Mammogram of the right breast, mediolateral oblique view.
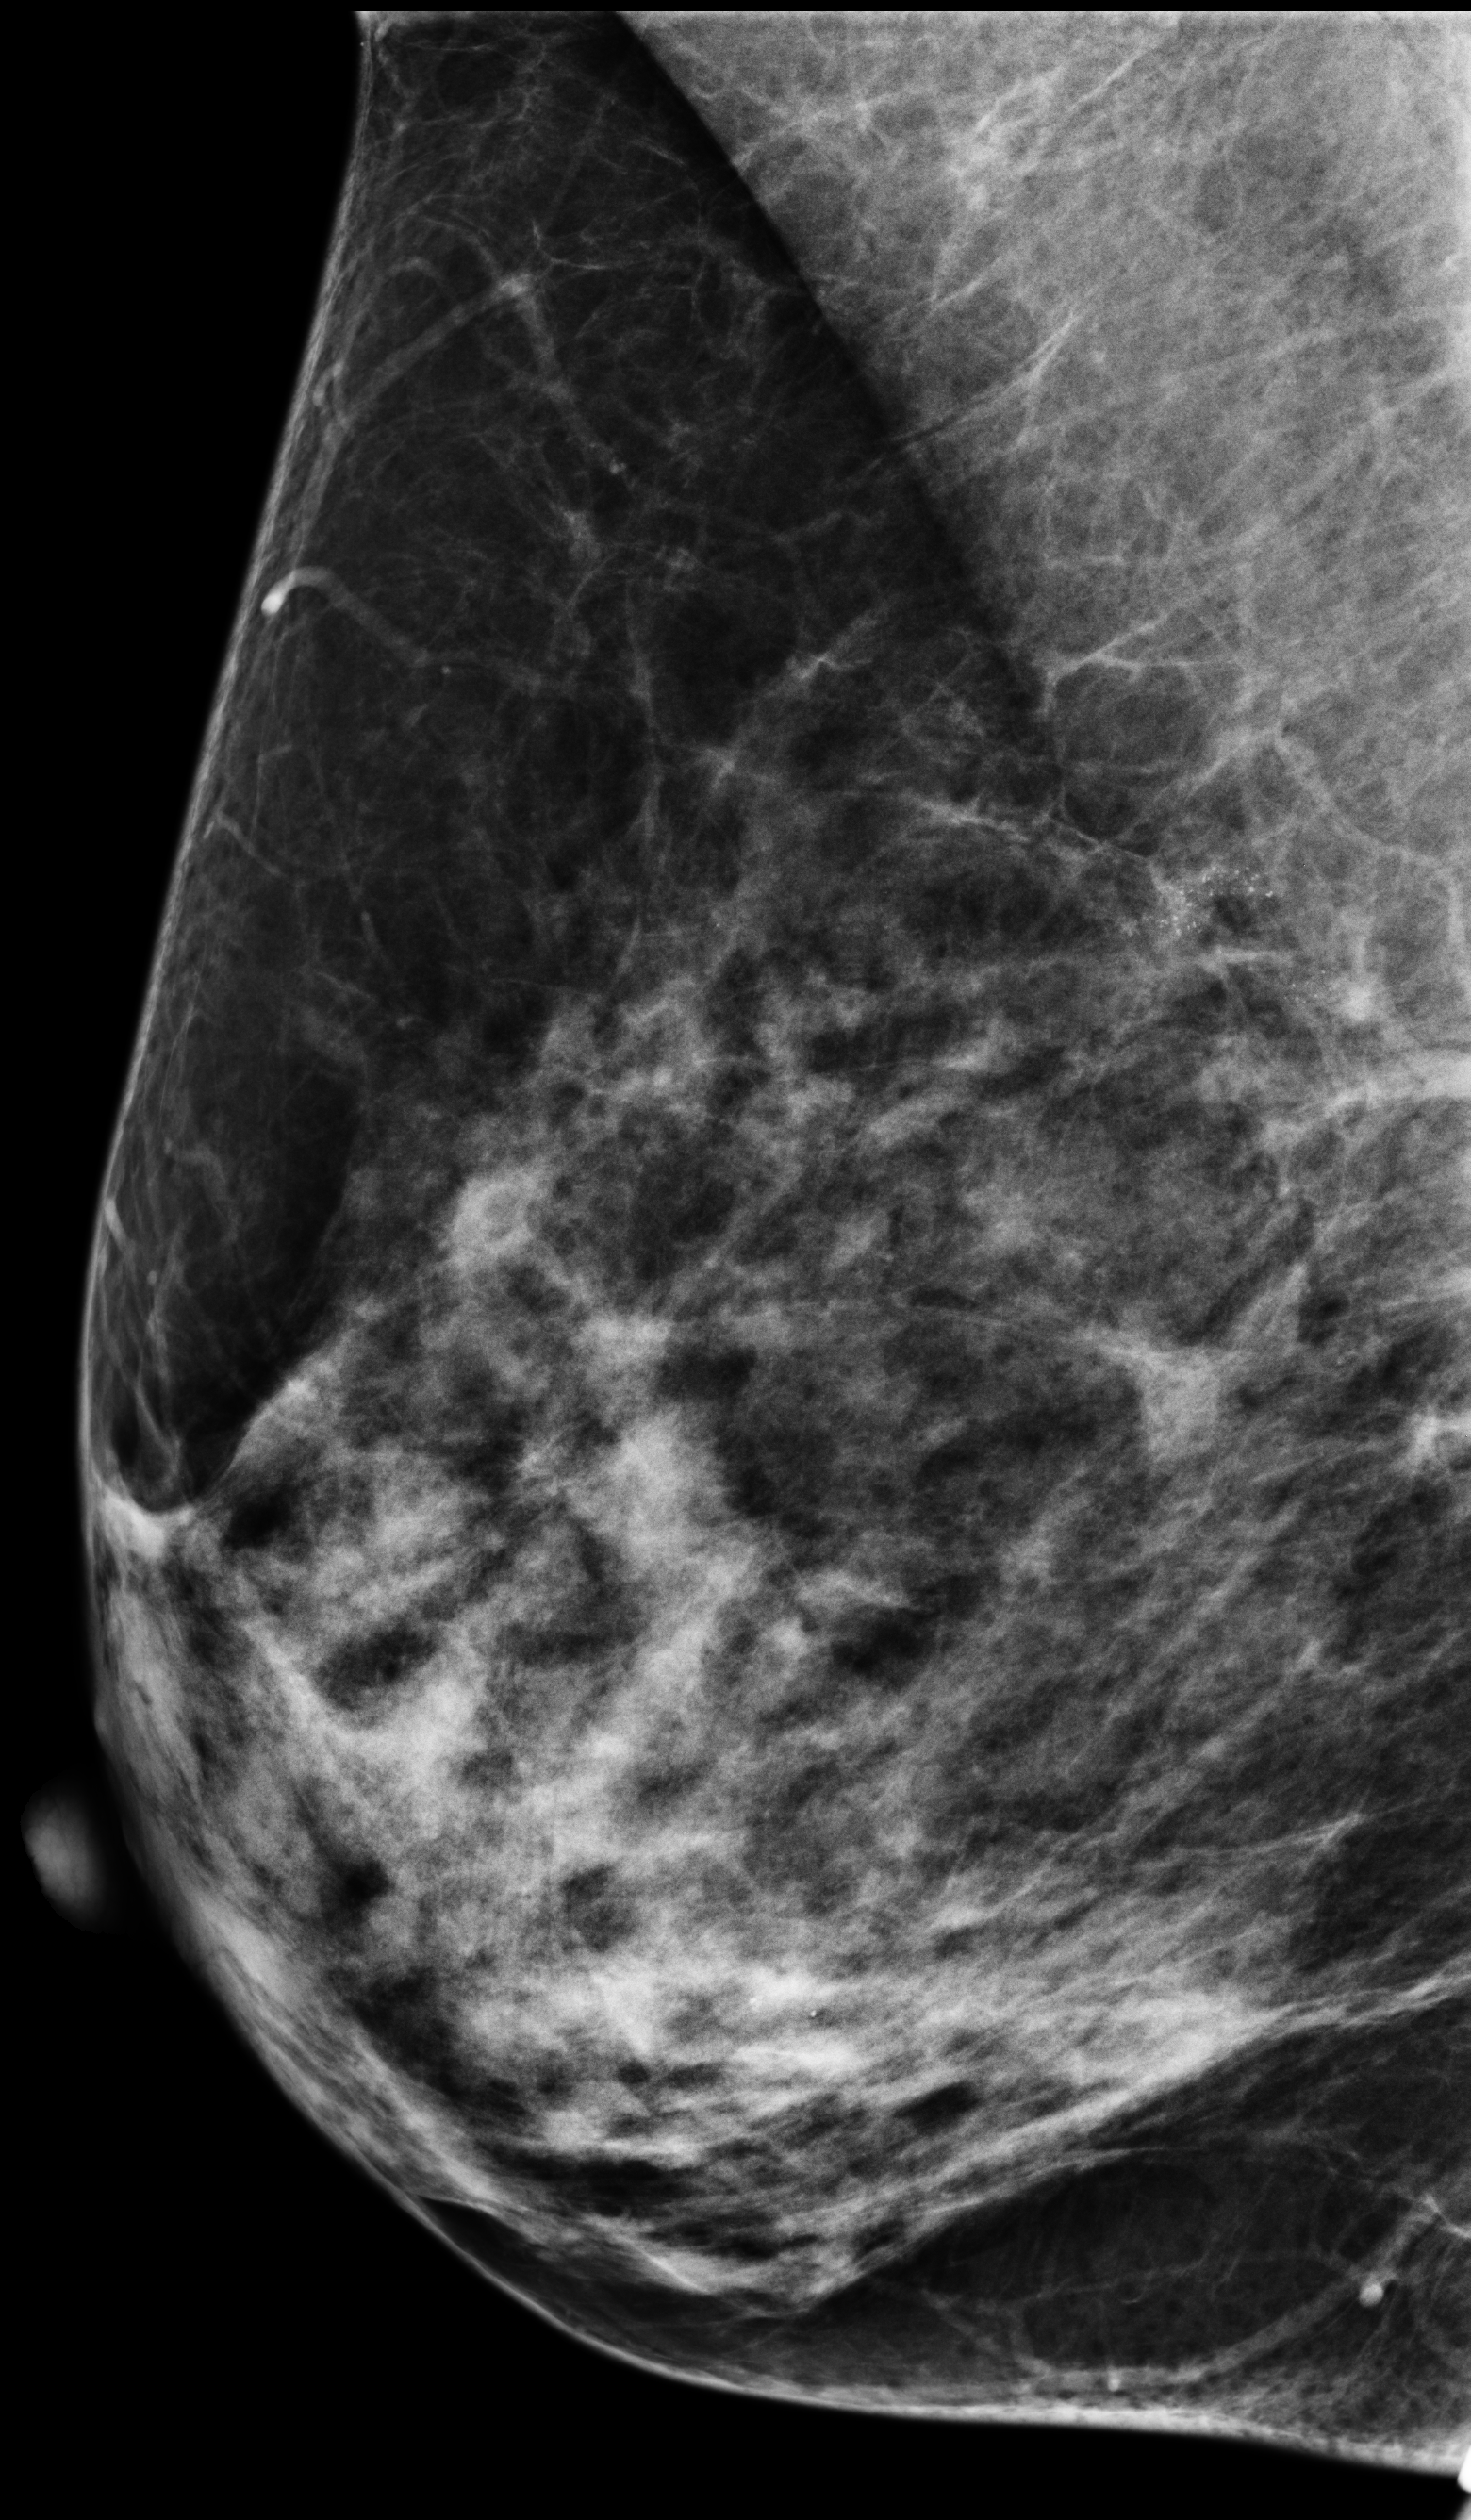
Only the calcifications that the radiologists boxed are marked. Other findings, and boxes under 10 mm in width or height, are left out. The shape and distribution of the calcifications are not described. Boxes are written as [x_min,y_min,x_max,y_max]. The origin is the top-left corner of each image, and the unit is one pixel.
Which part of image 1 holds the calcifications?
Marked in image 1: calcifications, at [1099,821,1408,1033].
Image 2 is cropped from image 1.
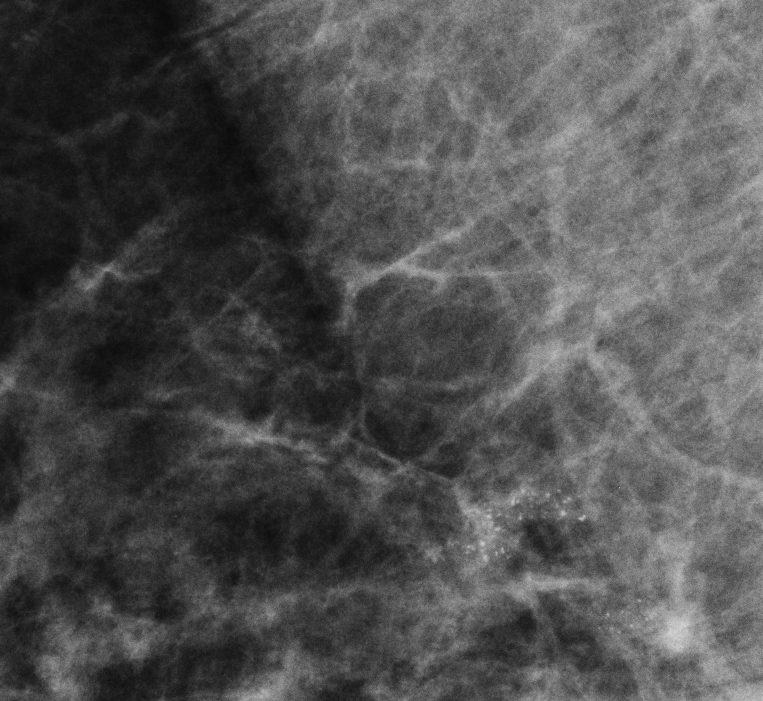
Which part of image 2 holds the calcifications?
In image 2, the box around the marked calcifications lies at [401,440,729,665].